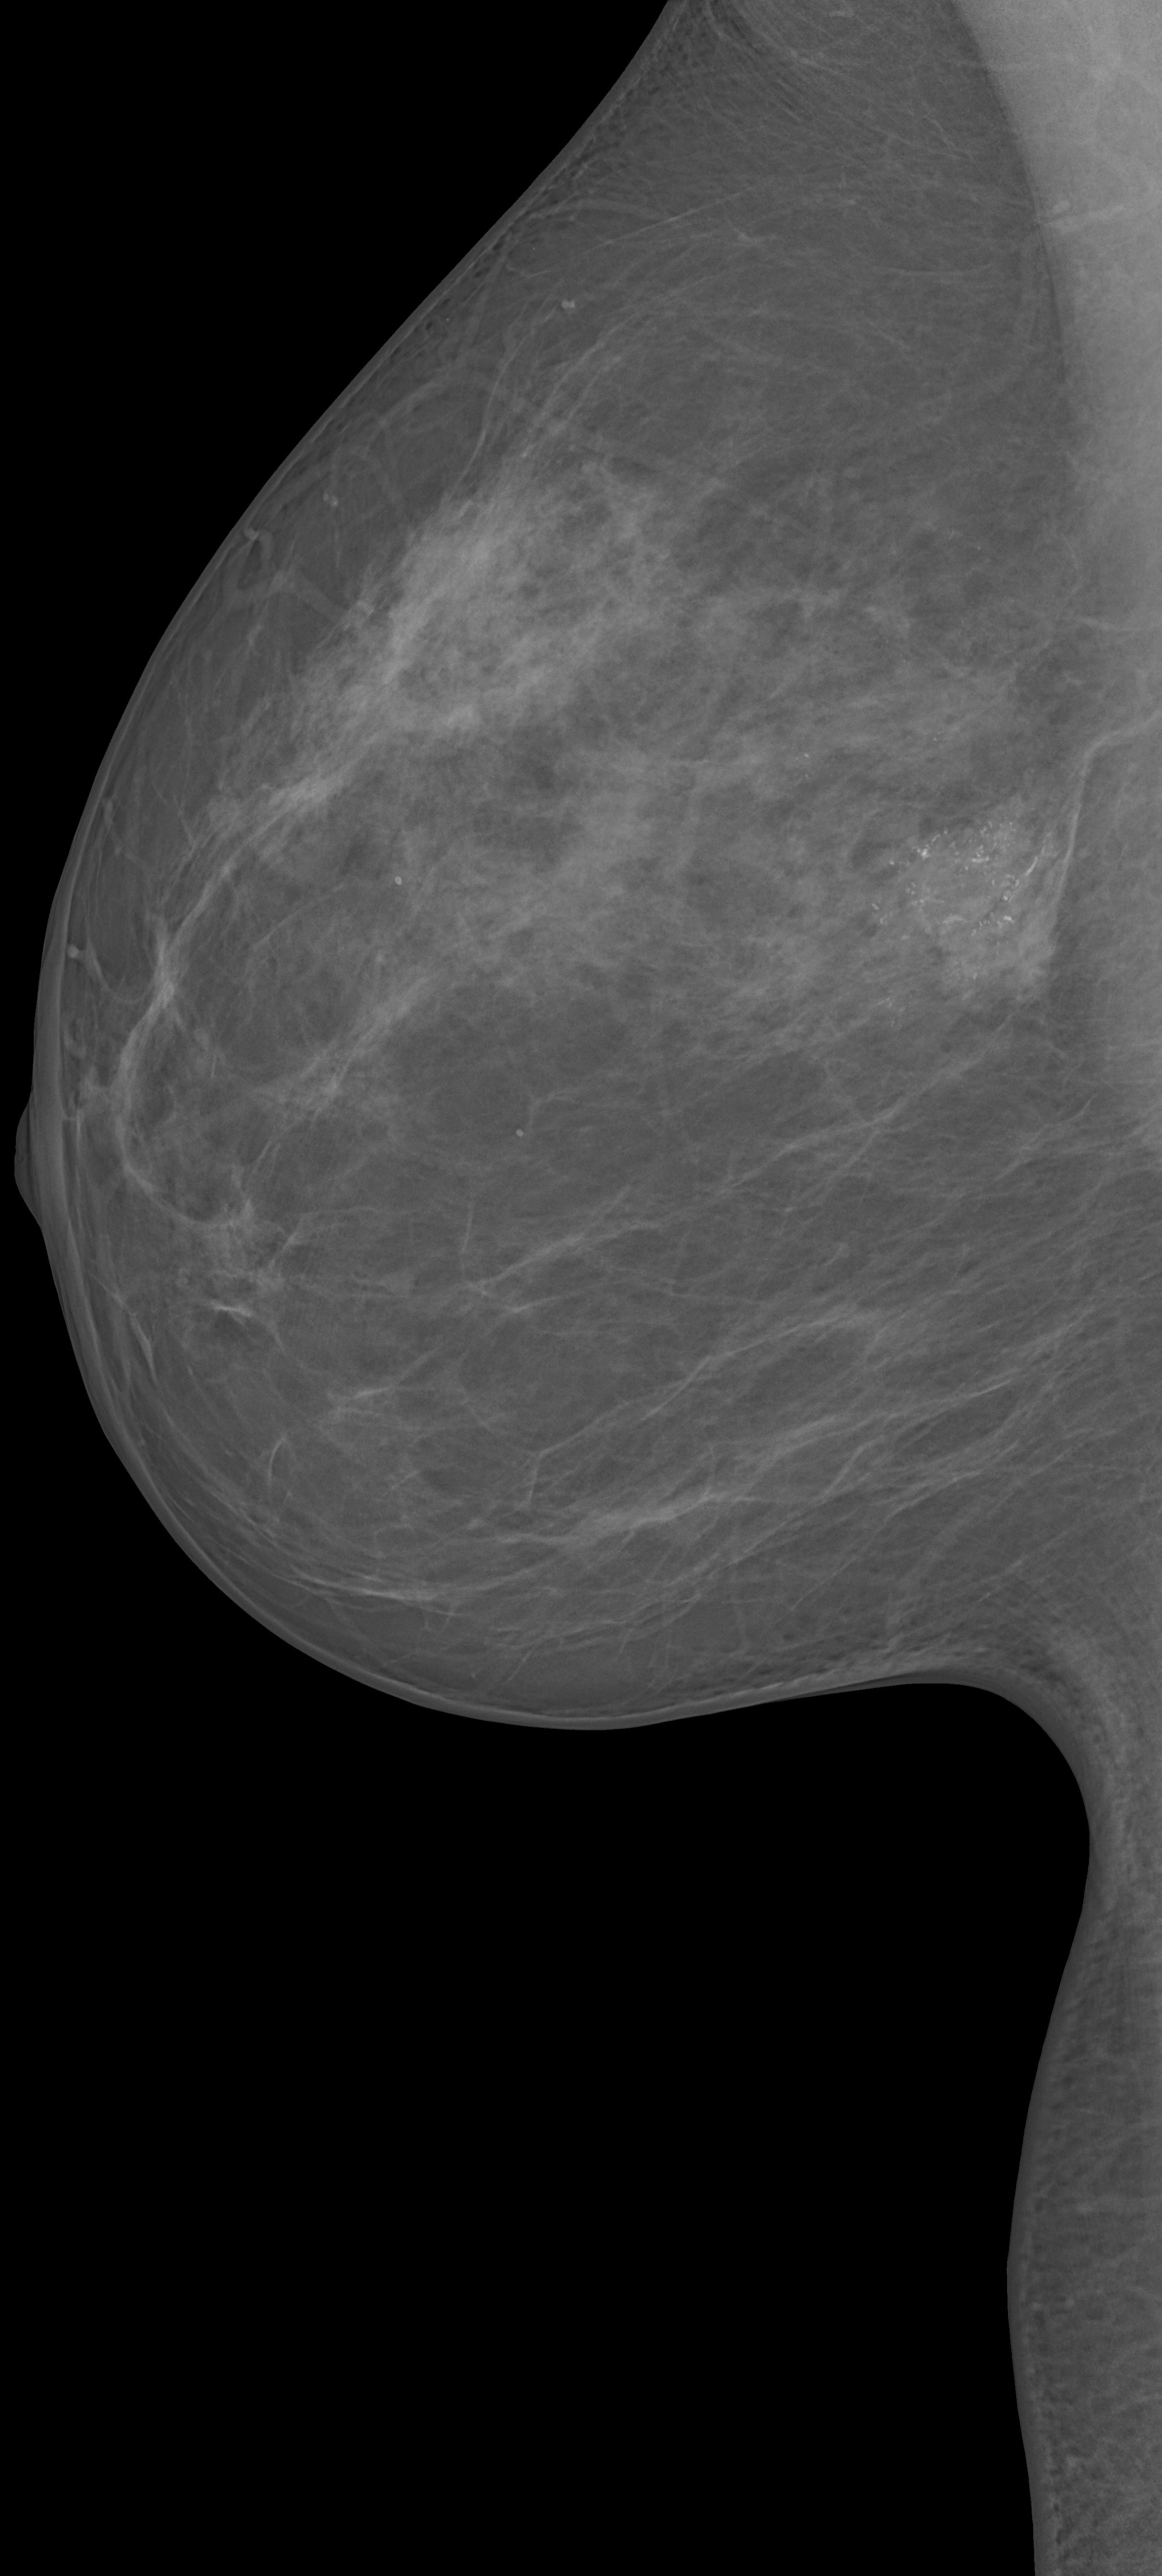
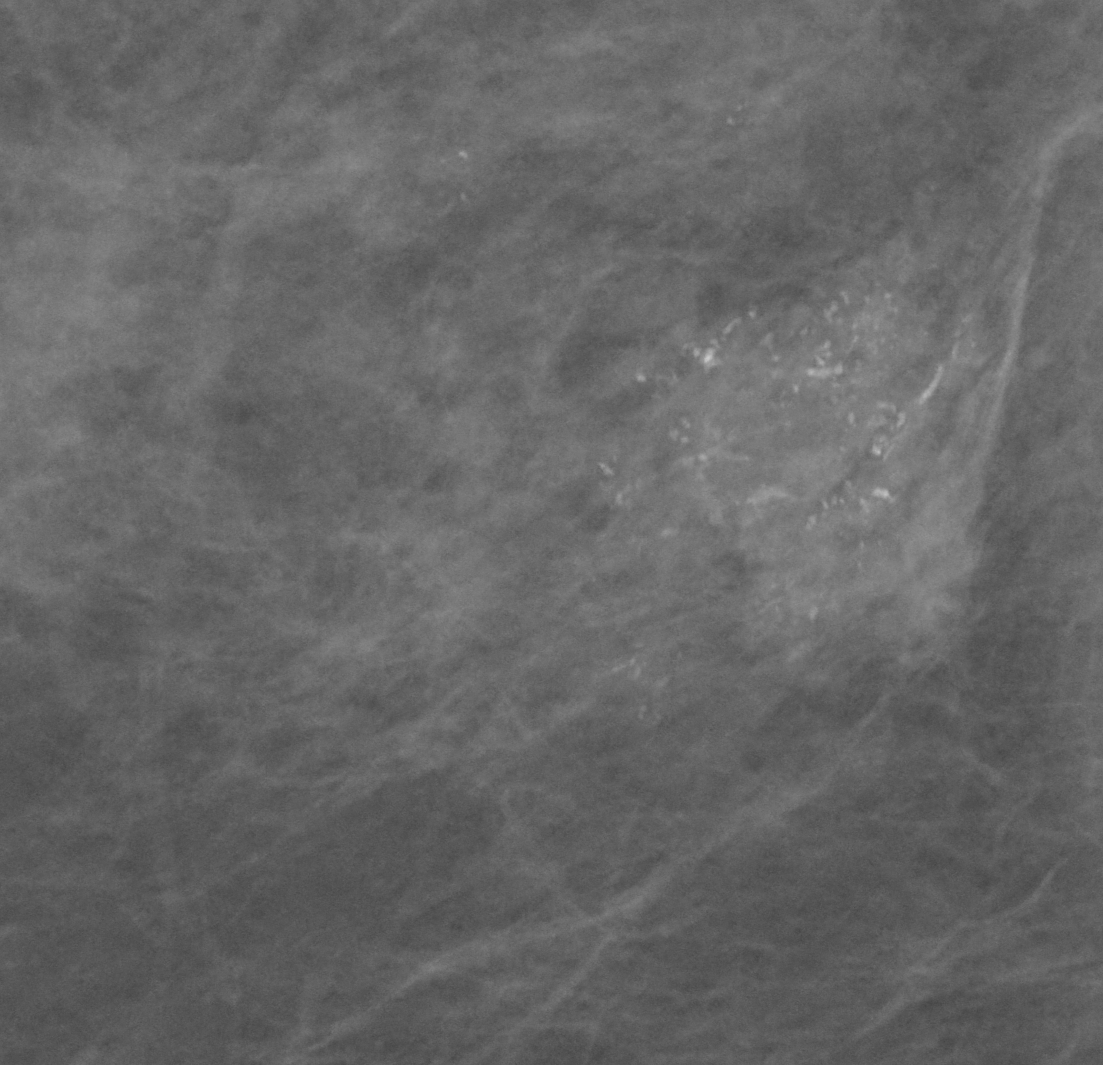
MLO view, right breast, digital mammogram.
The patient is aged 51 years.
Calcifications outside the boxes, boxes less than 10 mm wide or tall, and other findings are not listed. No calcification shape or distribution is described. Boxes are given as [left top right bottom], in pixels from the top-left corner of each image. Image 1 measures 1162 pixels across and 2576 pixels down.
In image 1, one box marks calcifications, at [844 781 1079 1004].
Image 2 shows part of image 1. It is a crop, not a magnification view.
Within this crop (image 2) the box around the marked calcifications lies at [541 208 1029 672].